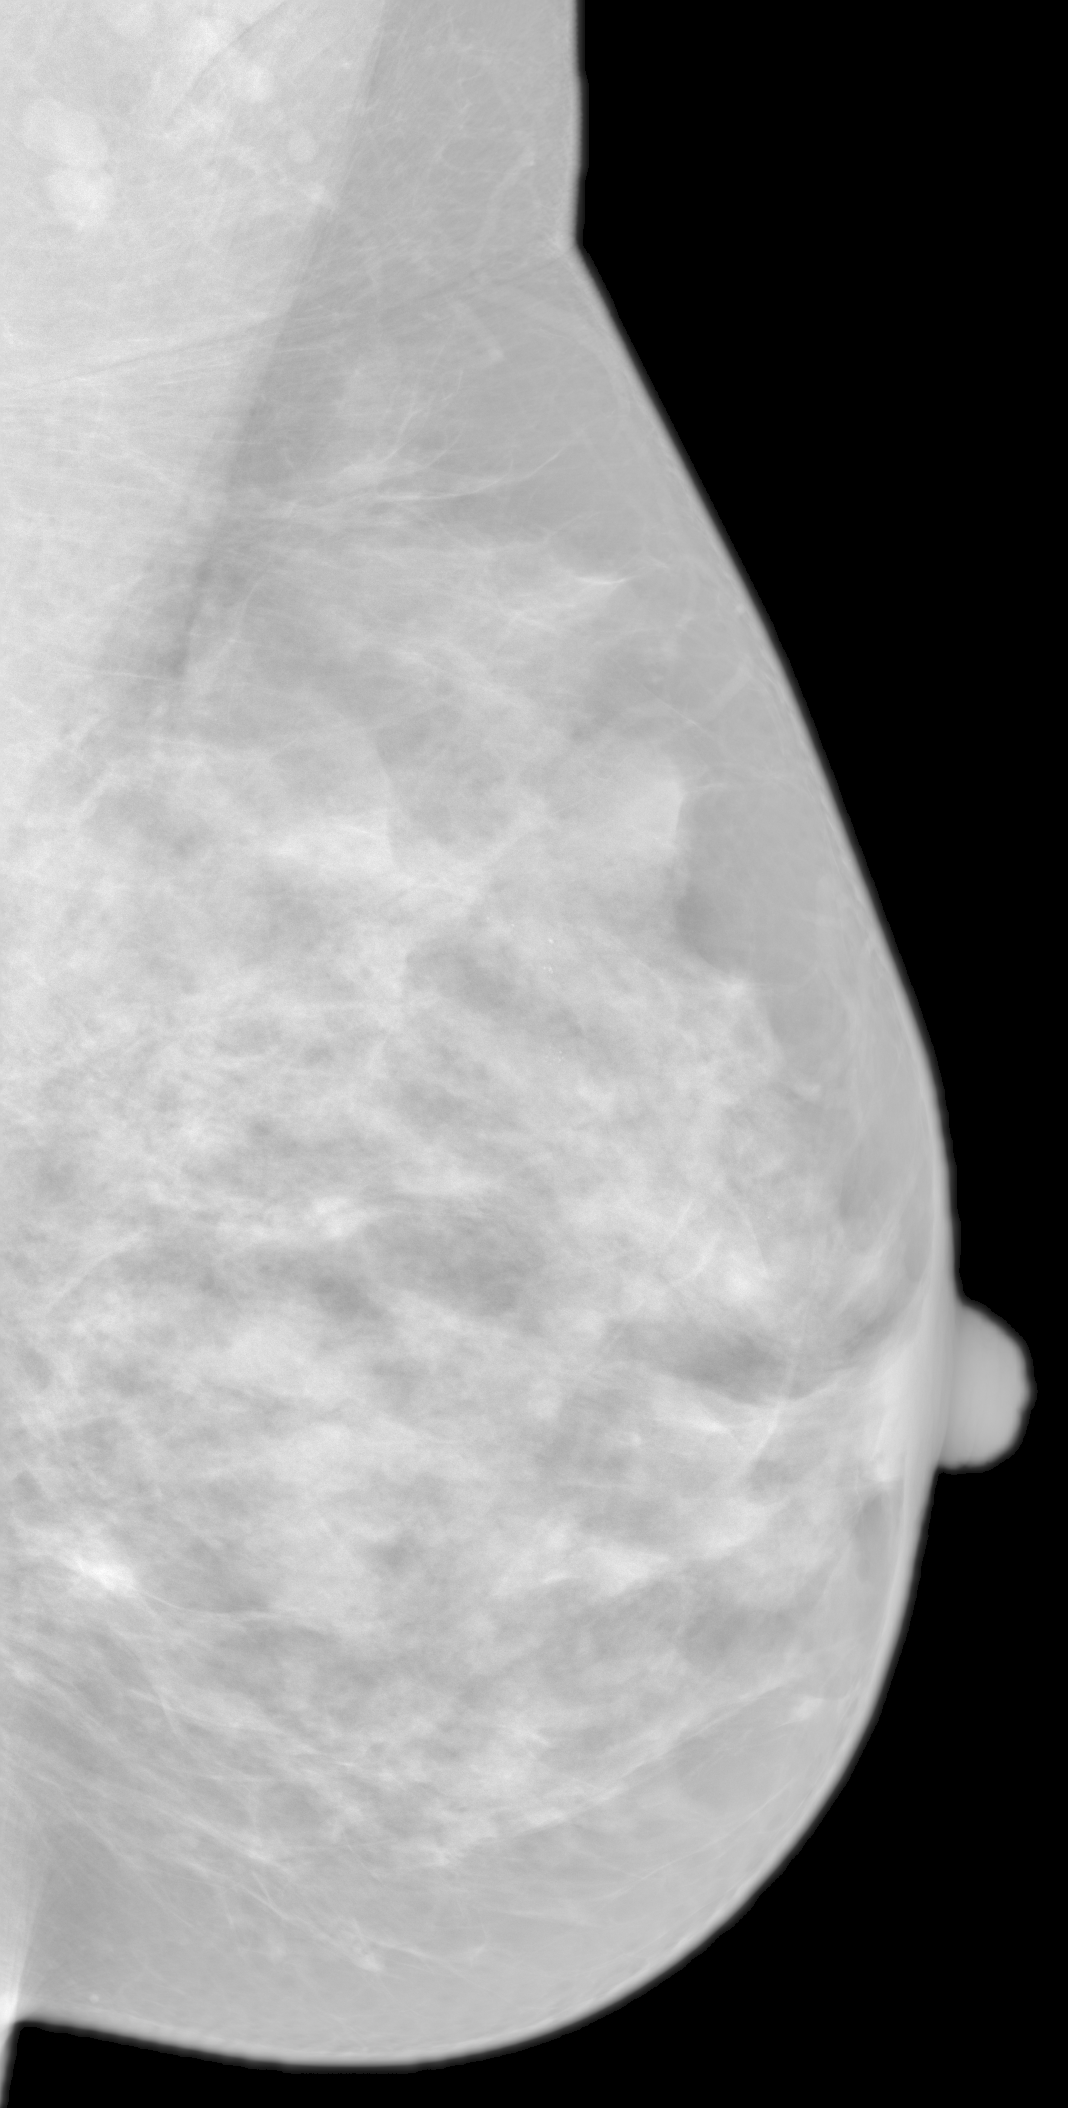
Examination: mammography. Left breast, mediolateral oblique (MLO) view.
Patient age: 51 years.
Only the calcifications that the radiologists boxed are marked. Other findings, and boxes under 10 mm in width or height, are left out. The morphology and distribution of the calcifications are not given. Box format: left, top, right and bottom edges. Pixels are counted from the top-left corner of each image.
Marked calcifications in image 1: (left=449, top=868, right=629, bottom=1017)
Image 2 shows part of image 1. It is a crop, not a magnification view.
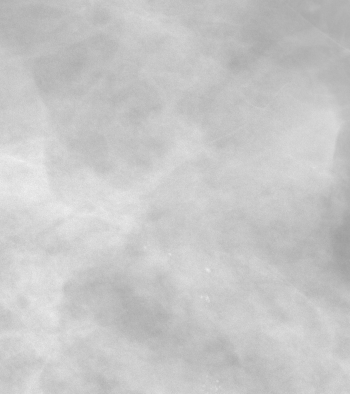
Marked calcifications in image 2: (left=106, top=197, right=286, bottom=346)